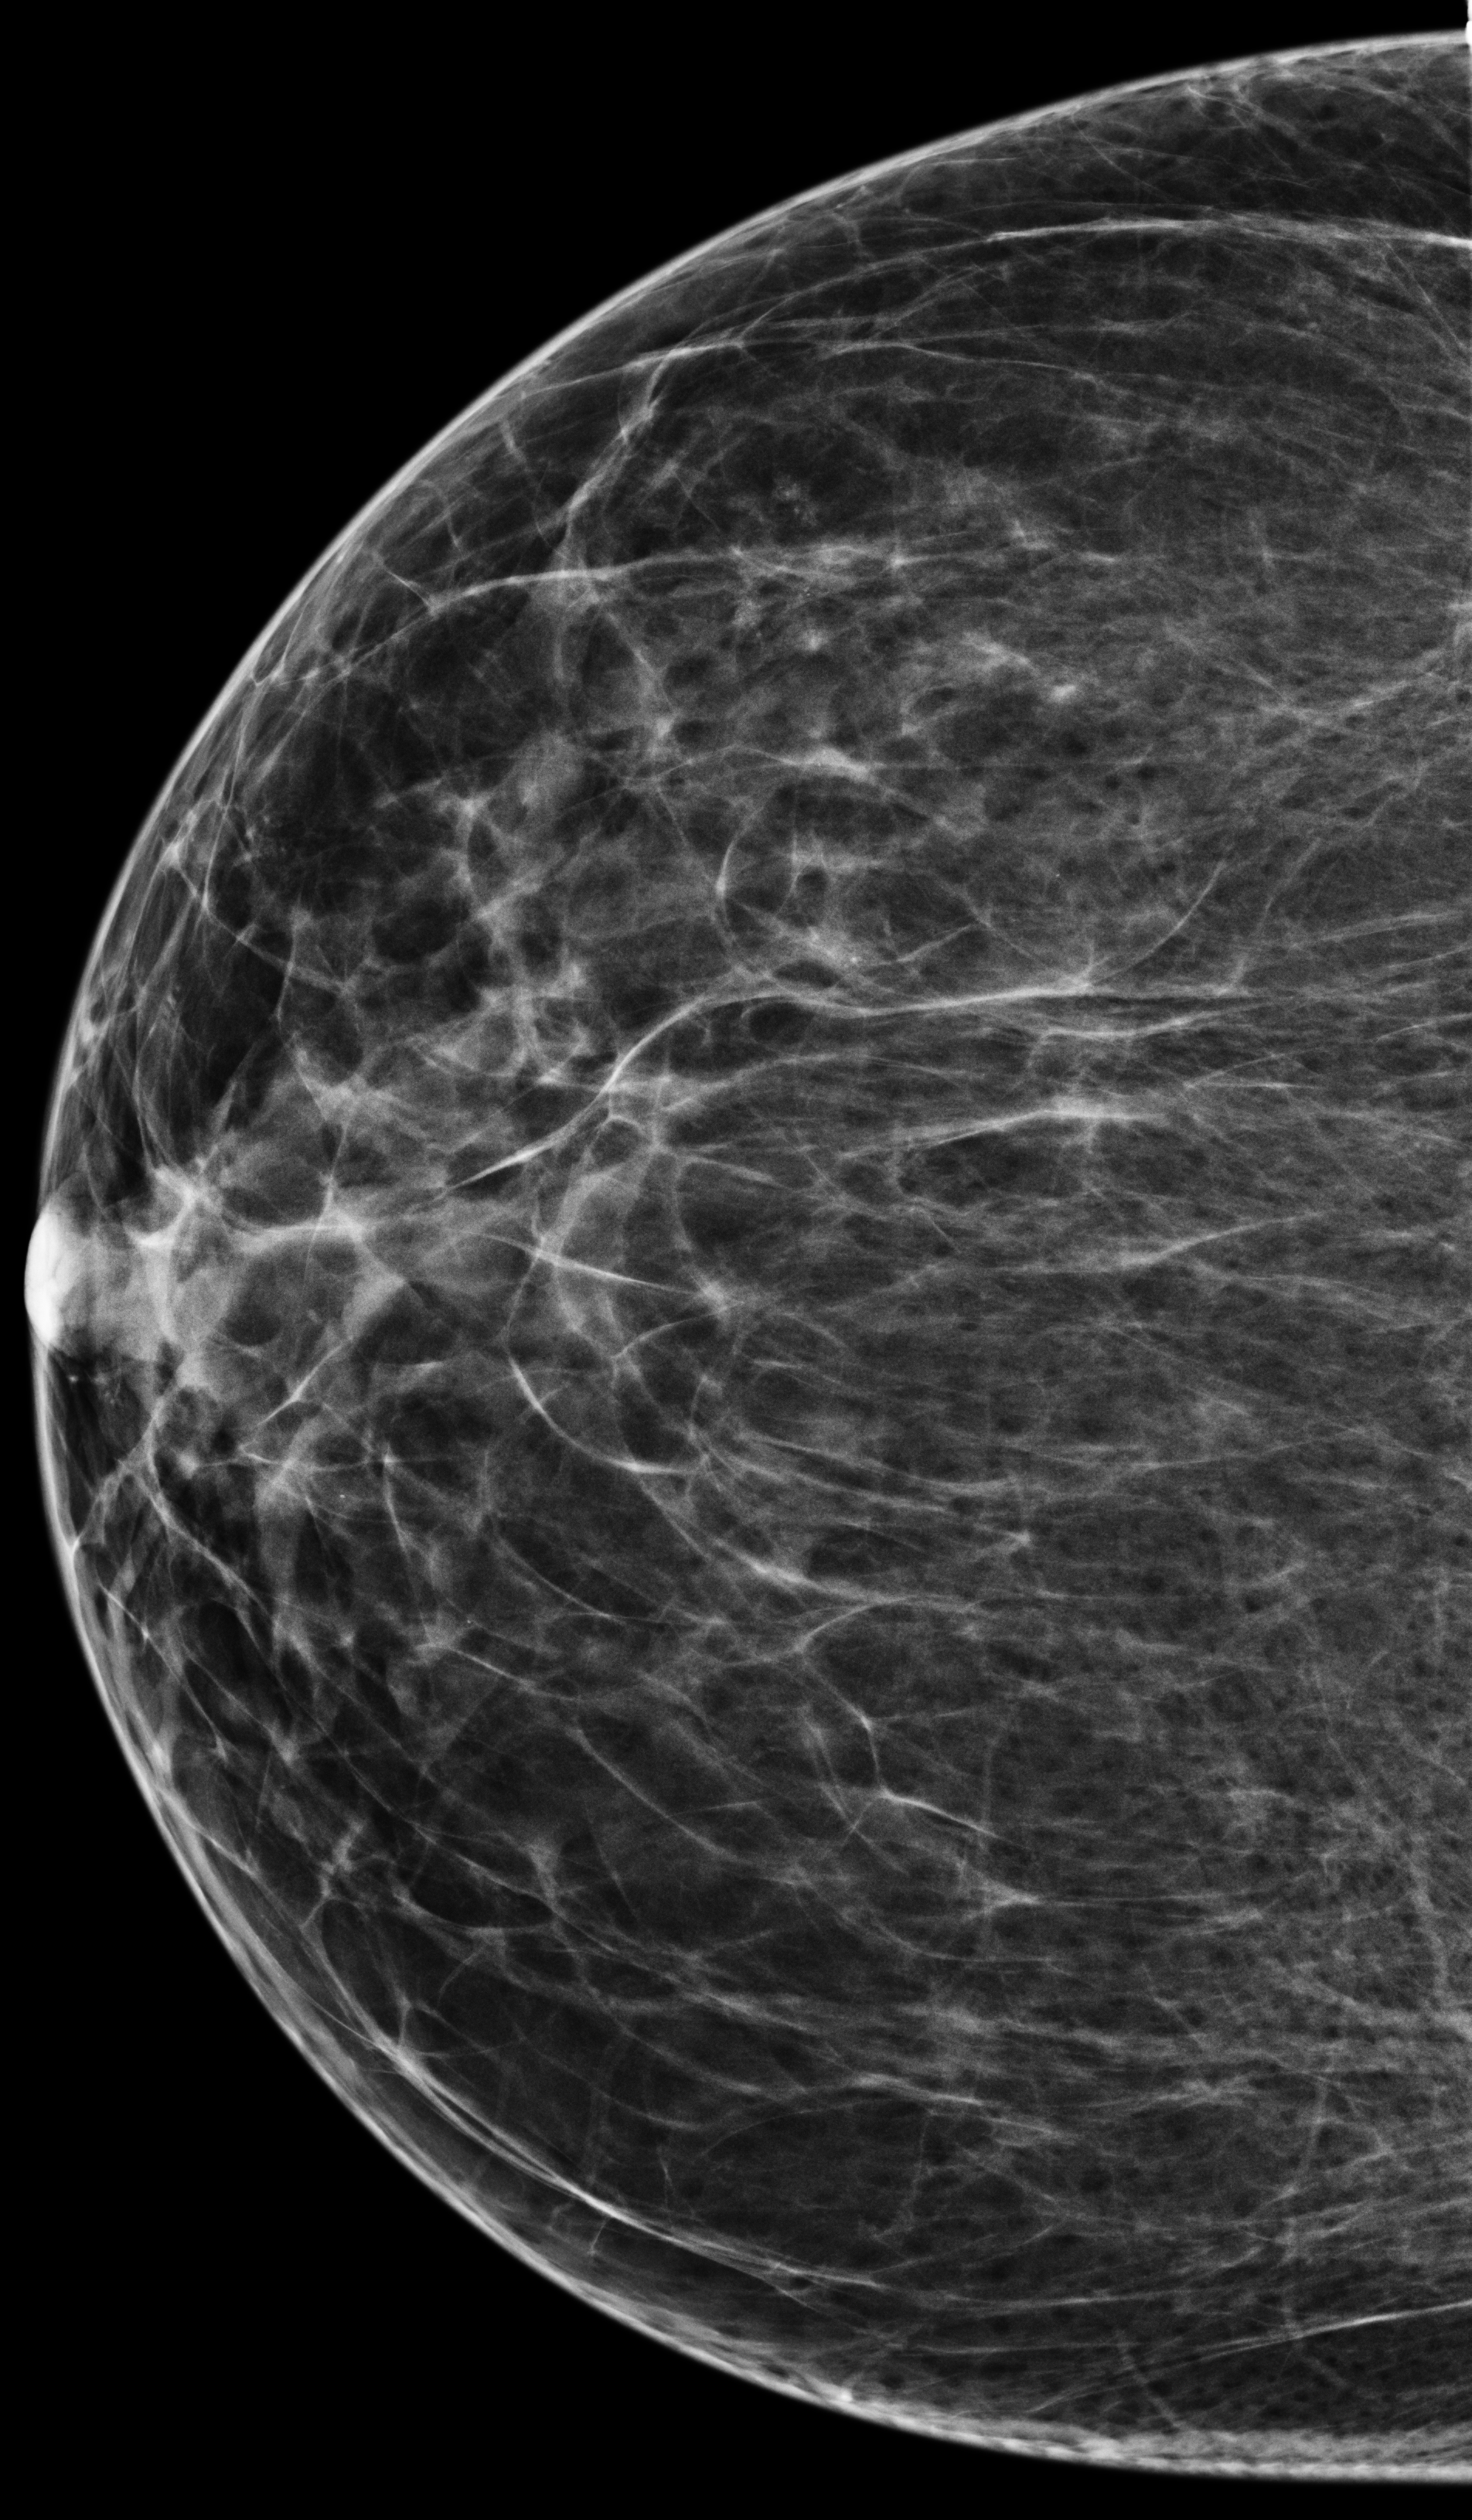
Examination: mammography. Right breast, CC view.
Acquired on a Hologic unit.
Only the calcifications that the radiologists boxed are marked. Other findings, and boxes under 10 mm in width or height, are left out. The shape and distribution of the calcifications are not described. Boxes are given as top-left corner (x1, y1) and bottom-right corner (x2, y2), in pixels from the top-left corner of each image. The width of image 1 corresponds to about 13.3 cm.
Marked in image 1: calcifications, at {"x1": 702, "y1": 466, "x2": 850, "y2": 668} and {"x1": 786, "y1": 884, "x2": 915, "y2": 1027}.
Size of the boxes: about 13 x 18 mm and 12 x 13 mm (width x height).
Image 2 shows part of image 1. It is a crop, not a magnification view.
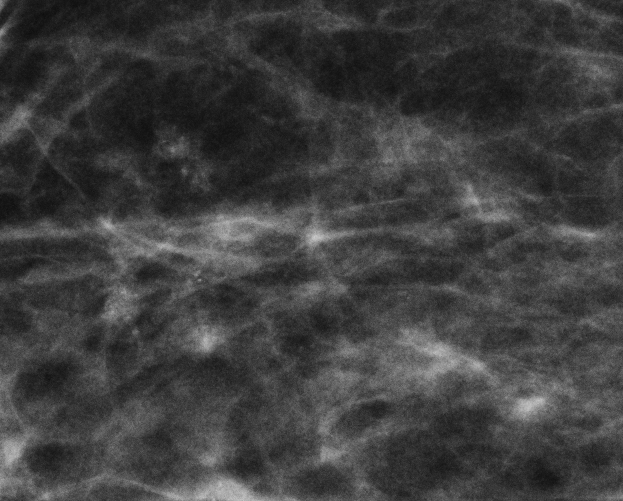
The marked calcifications lie within {"x1": 62, "y1": 114, "x2": 254, "y2": 375} in image 2.
Image 2 contains the first of the boxes listed for image 1.
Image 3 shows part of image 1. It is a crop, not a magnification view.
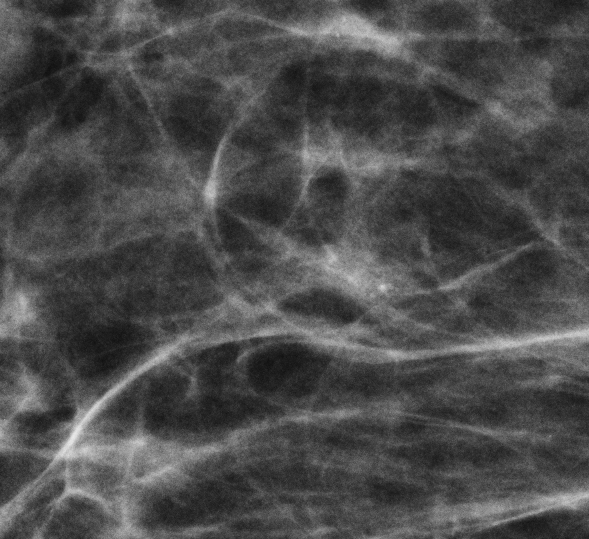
In image 3, one box marks calcifications, at {"x1": 295, "y1": 189, "x2": 461, "y2": 375}.
Image 3 contains the second of the boxes listed for image 1.